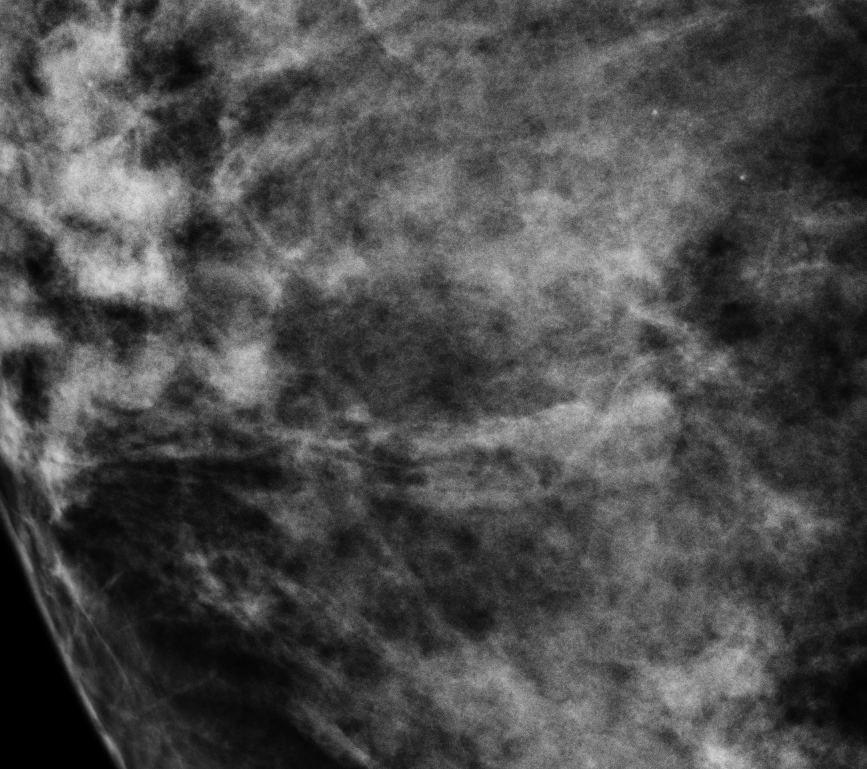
Part of a mammogram, cropped from the full view.
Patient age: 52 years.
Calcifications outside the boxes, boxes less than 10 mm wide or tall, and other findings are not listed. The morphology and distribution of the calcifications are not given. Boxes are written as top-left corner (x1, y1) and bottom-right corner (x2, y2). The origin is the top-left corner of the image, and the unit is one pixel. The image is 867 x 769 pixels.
In the image, one box marks calcifications, at (x1=631, y1=96, x2=867, y2=278).